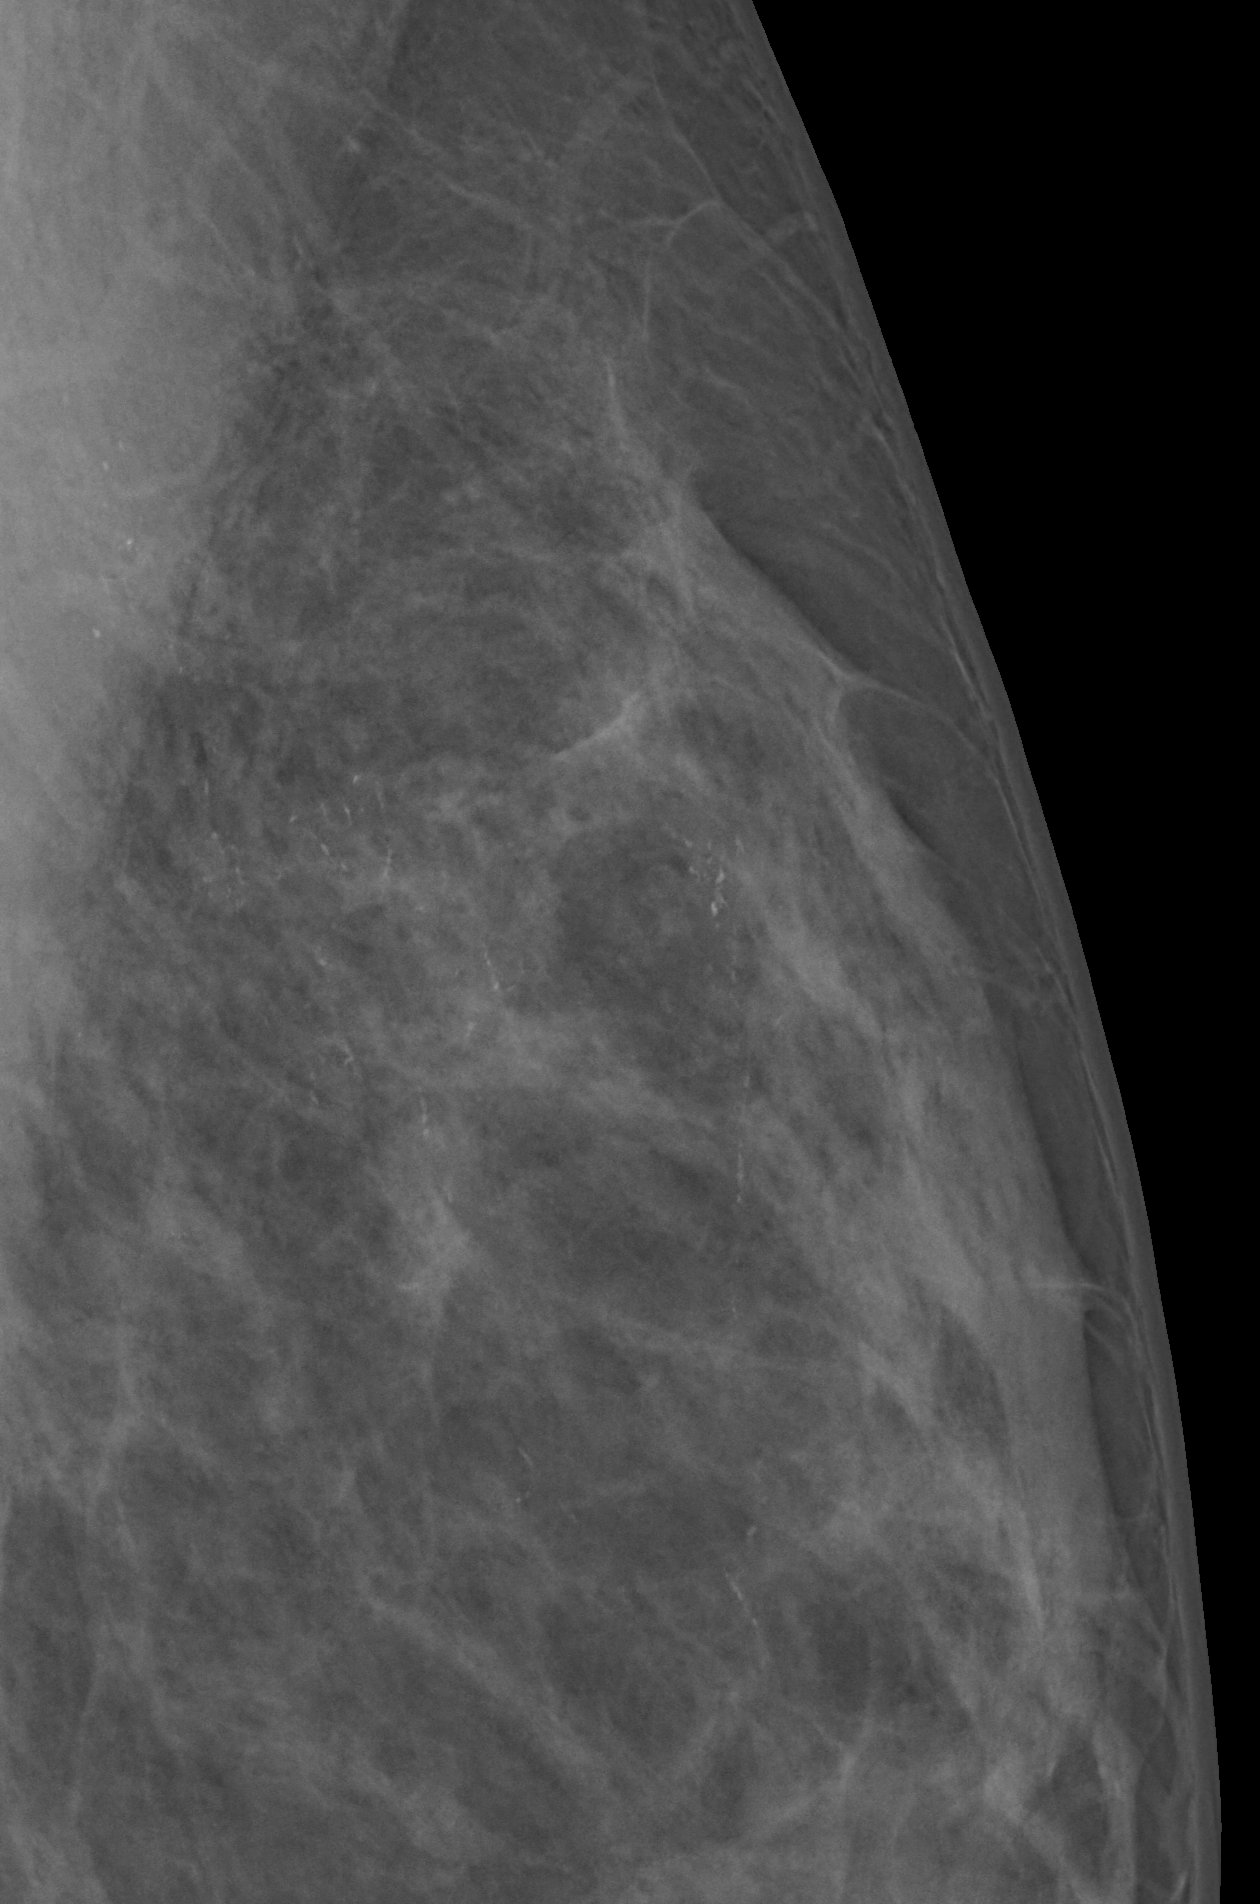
Close-up crop from a mammogram.
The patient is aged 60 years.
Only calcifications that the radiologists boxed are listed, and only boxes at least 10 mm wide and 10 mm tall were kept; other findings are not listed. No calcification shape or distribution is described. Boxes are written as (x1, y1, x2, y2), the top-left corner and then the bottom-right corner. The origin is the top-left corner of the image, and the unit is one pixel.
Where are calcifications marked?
Microcalcifications are marked (one box): (38, 409, 794, 1686).